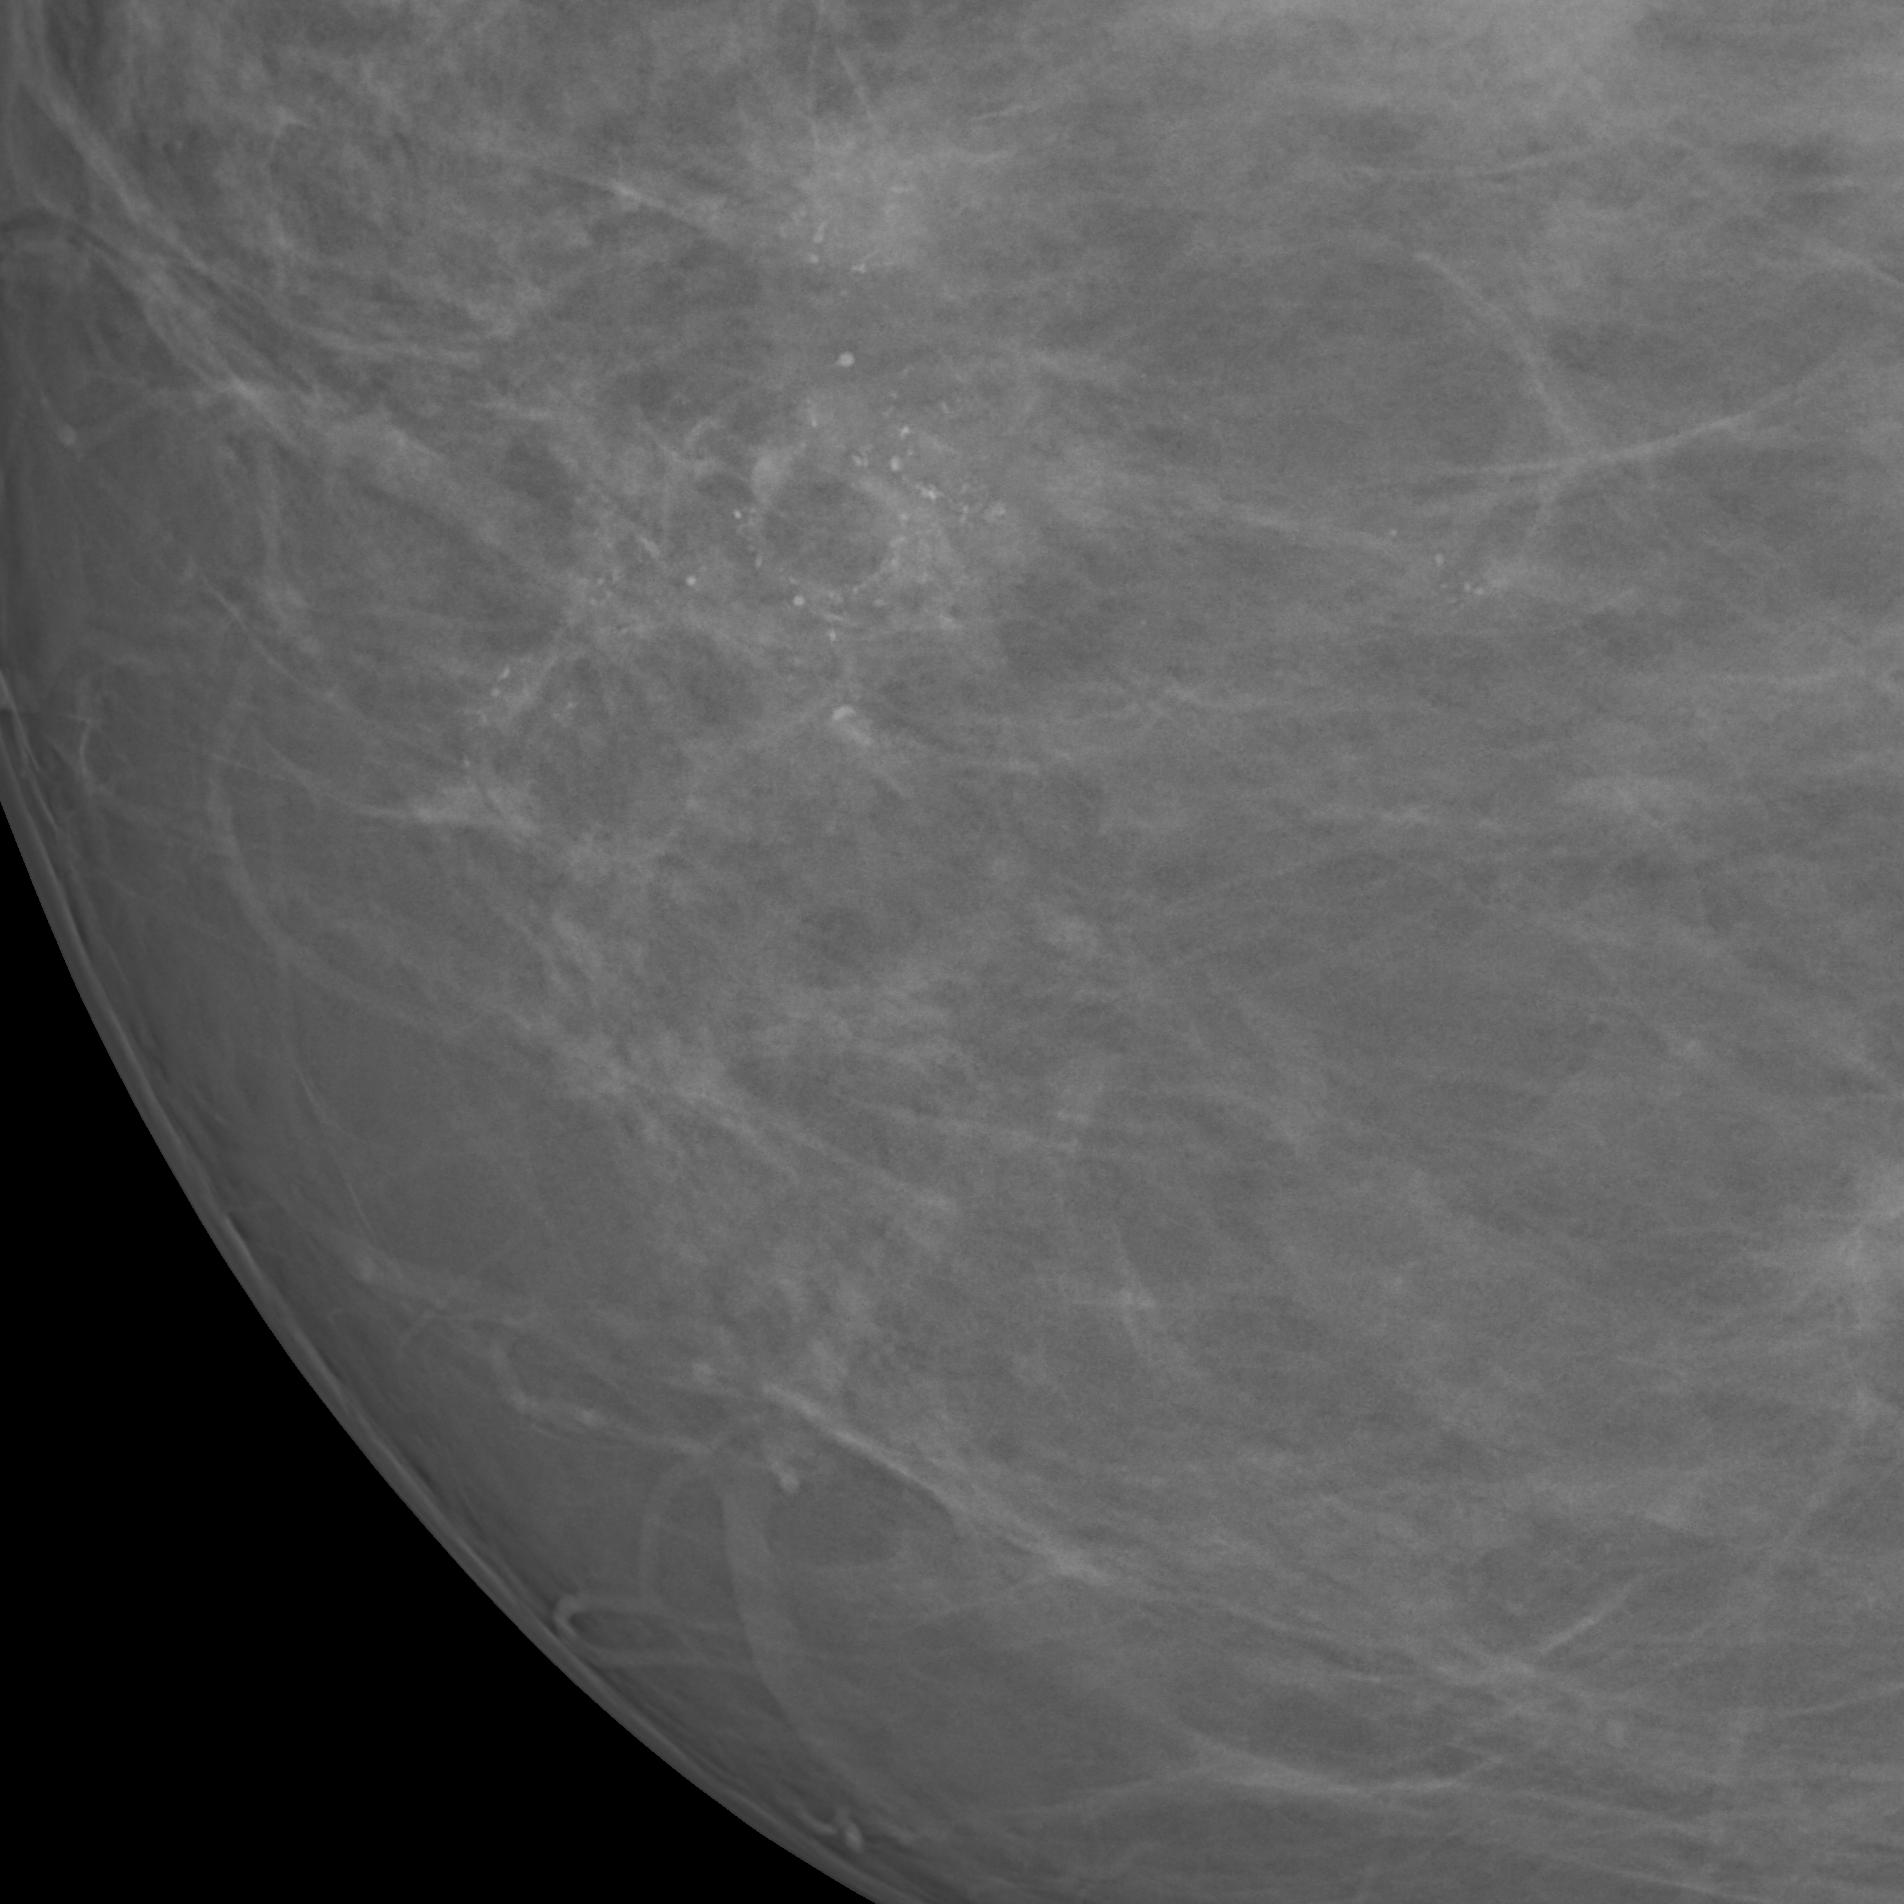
Close-up crop from a mammogram.
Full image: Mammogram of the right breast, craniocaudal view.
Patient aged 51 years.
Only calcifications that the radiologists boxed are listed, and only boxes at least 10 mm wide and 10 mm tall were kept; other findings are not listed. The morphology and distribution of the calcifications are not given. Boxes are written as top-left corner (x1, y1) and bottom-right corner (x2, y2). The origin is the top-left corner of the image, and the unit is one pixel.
In the image, one box marks calcifications, at (x1=344, y1=107, x2=1564, y2=779).